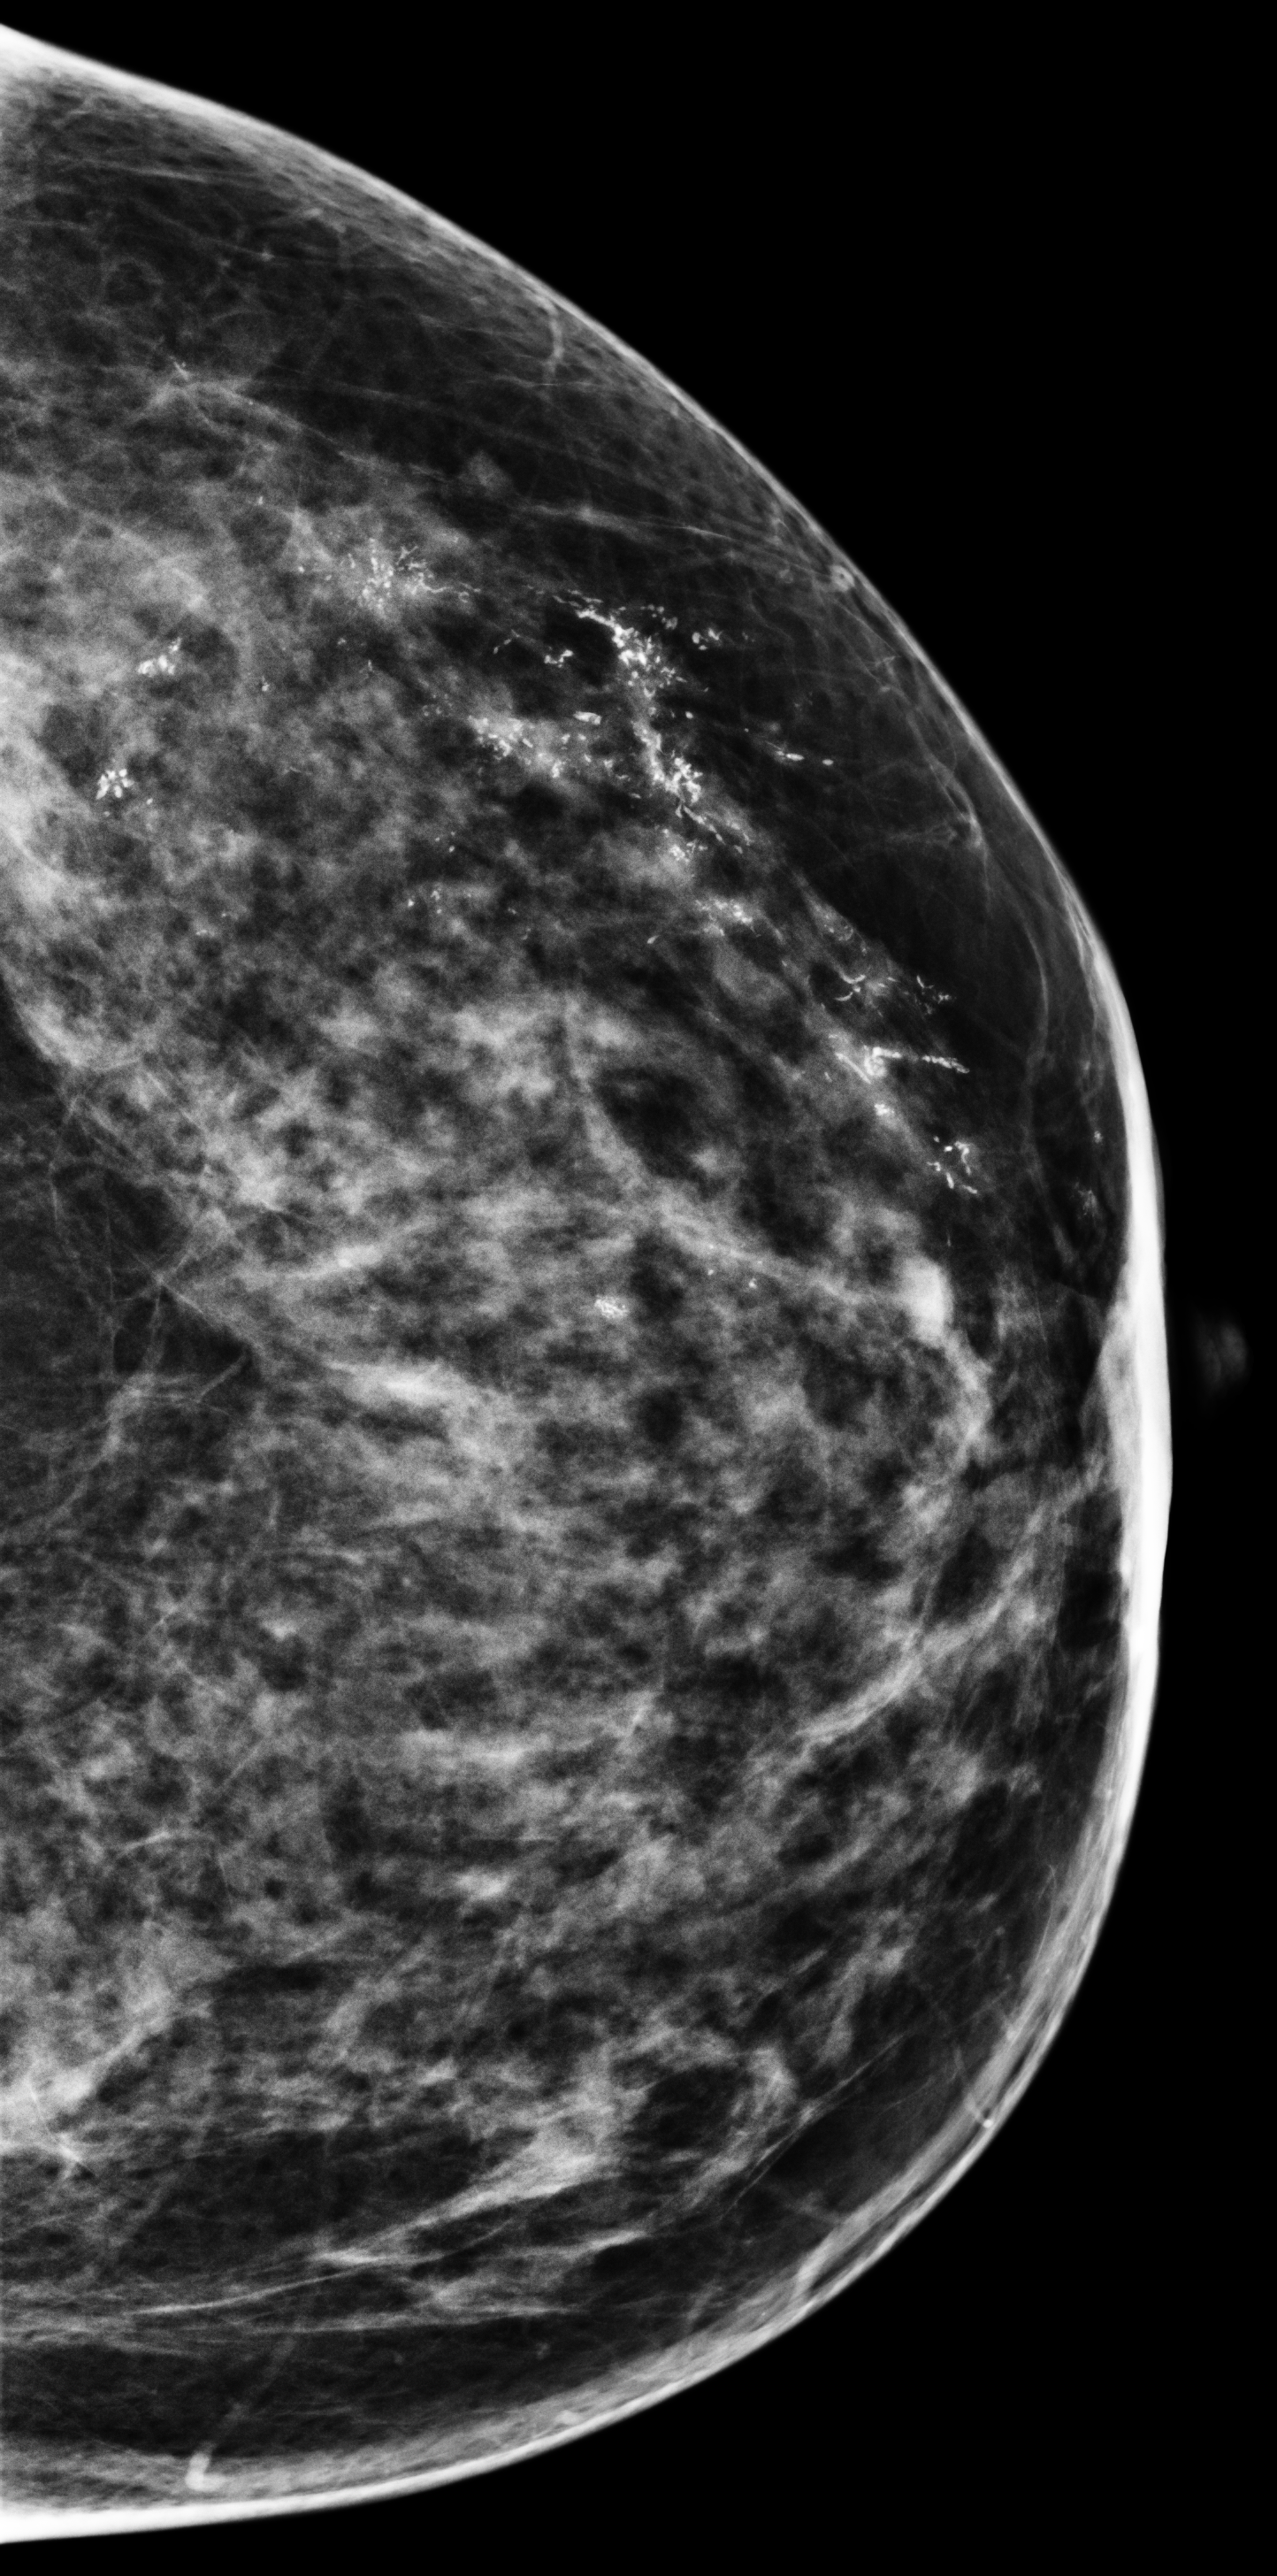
Mammogram of the left breast, craniocaudal (CC) view.
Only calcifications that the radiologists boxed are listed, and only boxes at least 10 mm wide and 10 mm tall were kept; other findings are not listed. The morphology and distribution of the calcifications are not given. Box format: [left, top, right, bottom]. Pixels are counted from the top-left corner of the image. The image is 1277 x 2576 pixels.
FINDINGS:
The radiologists marked microcalcifications: [37, 345, 1021, 1300].